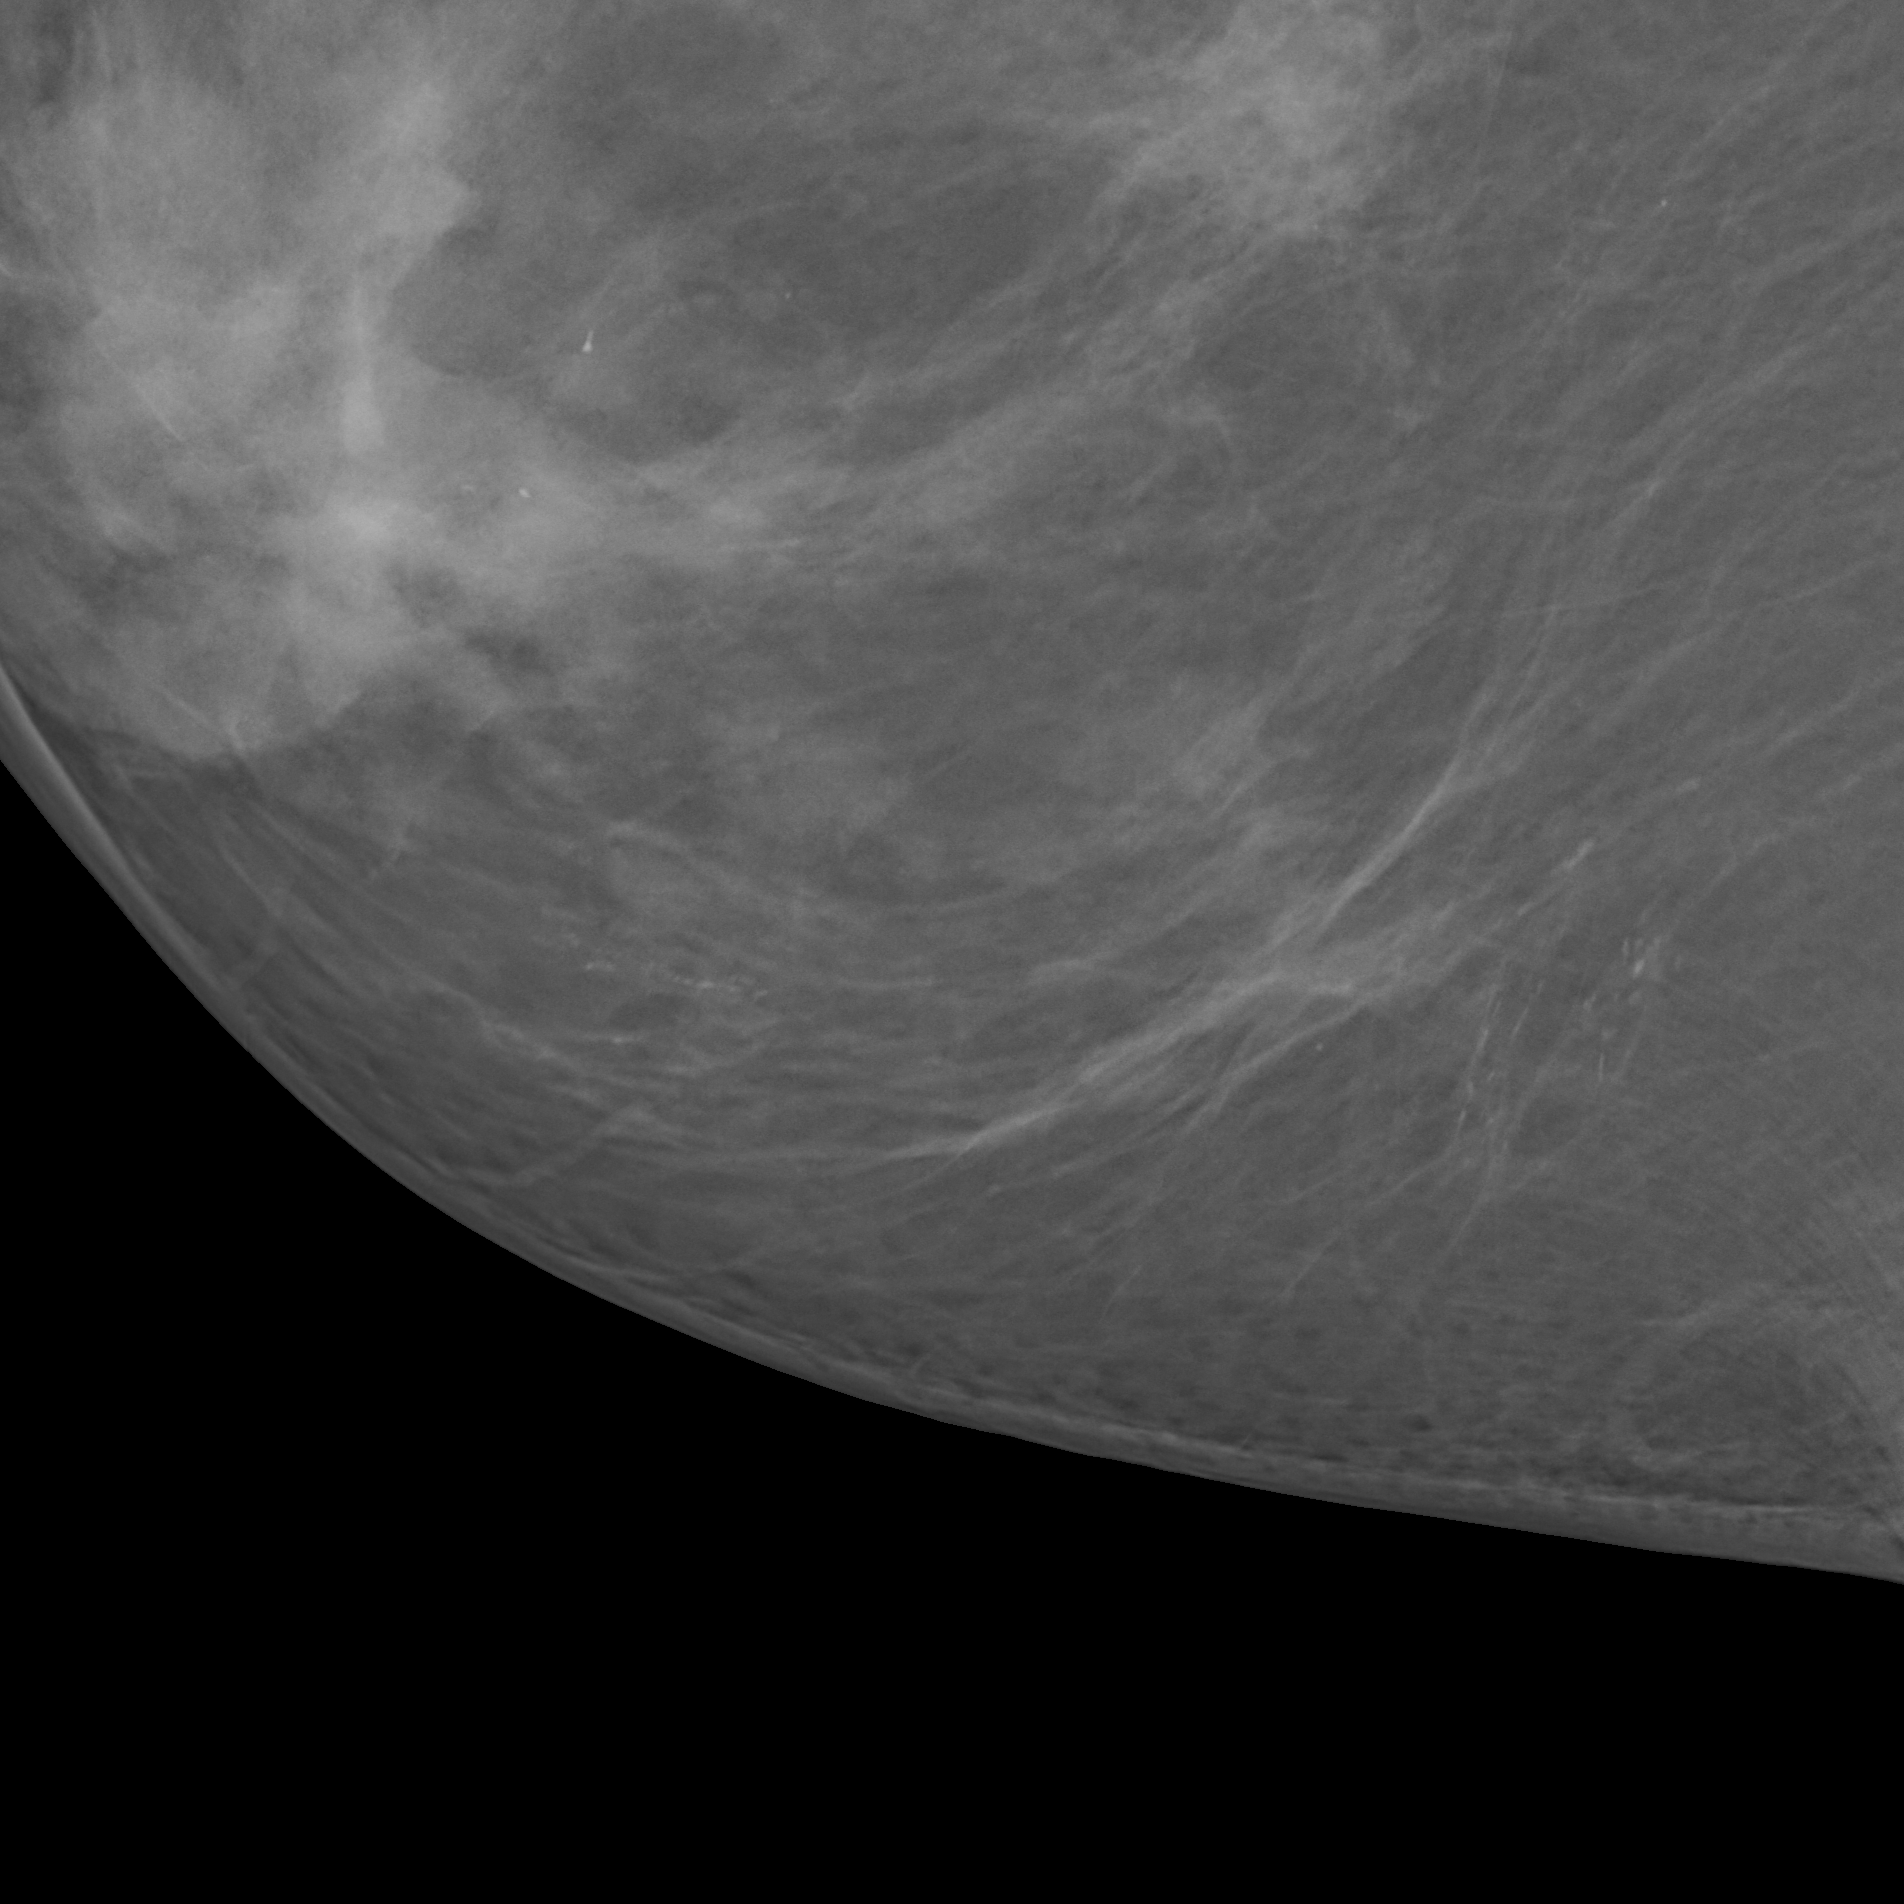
This image is cropped from a mammogram.
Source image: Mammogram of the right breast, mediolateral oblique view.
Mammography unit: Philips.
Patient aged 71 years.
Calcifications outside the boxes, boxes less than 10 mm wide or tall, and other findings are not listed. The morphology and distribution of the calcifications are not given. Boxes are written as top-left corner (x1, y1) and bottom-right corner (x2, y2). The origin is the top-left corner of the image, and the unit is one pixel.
The radiologists marked microcalcifications: {"x1": 449, "y1": 765, "x2": 1711, "y2": 1187}.